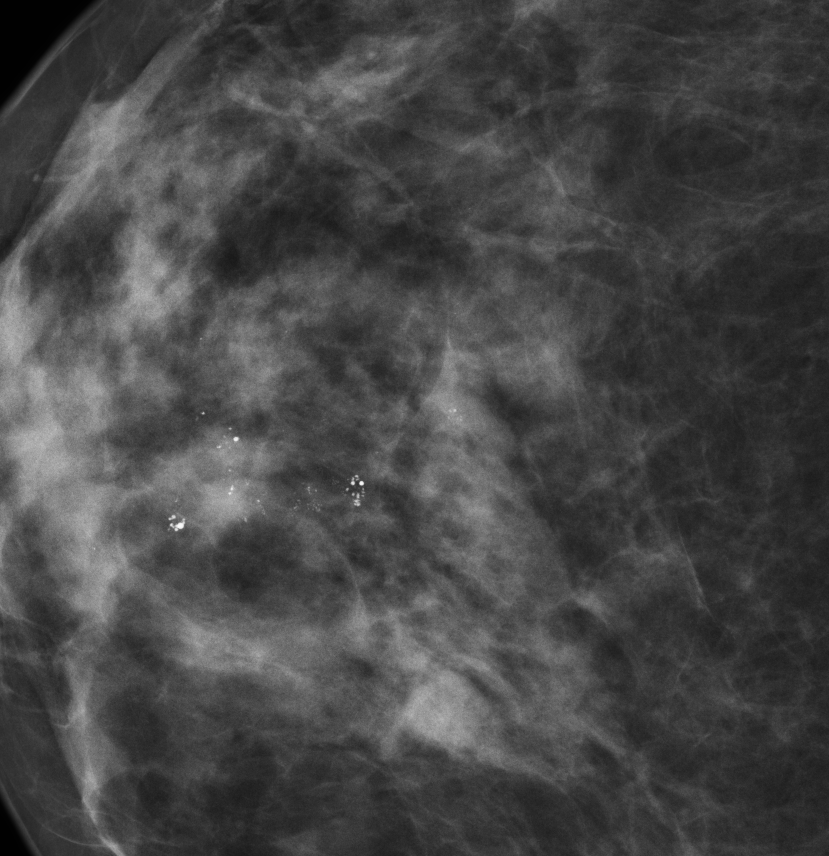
Part of a mammogram, cropped from the full view.
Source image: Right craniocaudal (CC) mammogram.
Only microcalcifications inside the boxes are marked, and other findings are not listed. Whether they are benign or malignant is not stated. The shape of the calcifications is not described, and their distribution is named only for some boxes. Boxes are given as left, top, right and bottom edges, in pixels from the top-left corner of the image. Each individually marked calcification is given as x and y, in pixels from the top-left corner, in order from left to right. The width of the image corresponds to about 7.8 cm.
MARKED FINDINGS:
In the image, one box marks microcalcifications, at (left=141, top=388, right=482, bottom=545).
The box measures about 32 x 15 mm (width x height).
The radiologists marked 34 calcifications individually, at (x=171, y=525), (x=173, y=516), (x=176, y=500), (x=180, y=525), (x=196, y=419), (x=203, y=413), (x=219, y=446), (x=224, y=436), (x=229, y=470), (x=229, y=493), (x=230, y=428), (x=231, y=488), (x=235, y=439), (x=245, y=519), (x=258, y=500), (x=295, y=507), (x=298, y=500), (x=308, y=488), (x=316, y=490), (x=318, y=510), (x=336, y=481), (x=347, y=489), (x=352, y=483), (x=353, y=494), (x=356, y=475), (x=357, y=504), (x=358, y=495), (x=361, y=483), (x=363, y=491), (x=363, y=495), (x=449, y=418), (x=450, y=410), (x=454, y=410), (x=460, y=419).